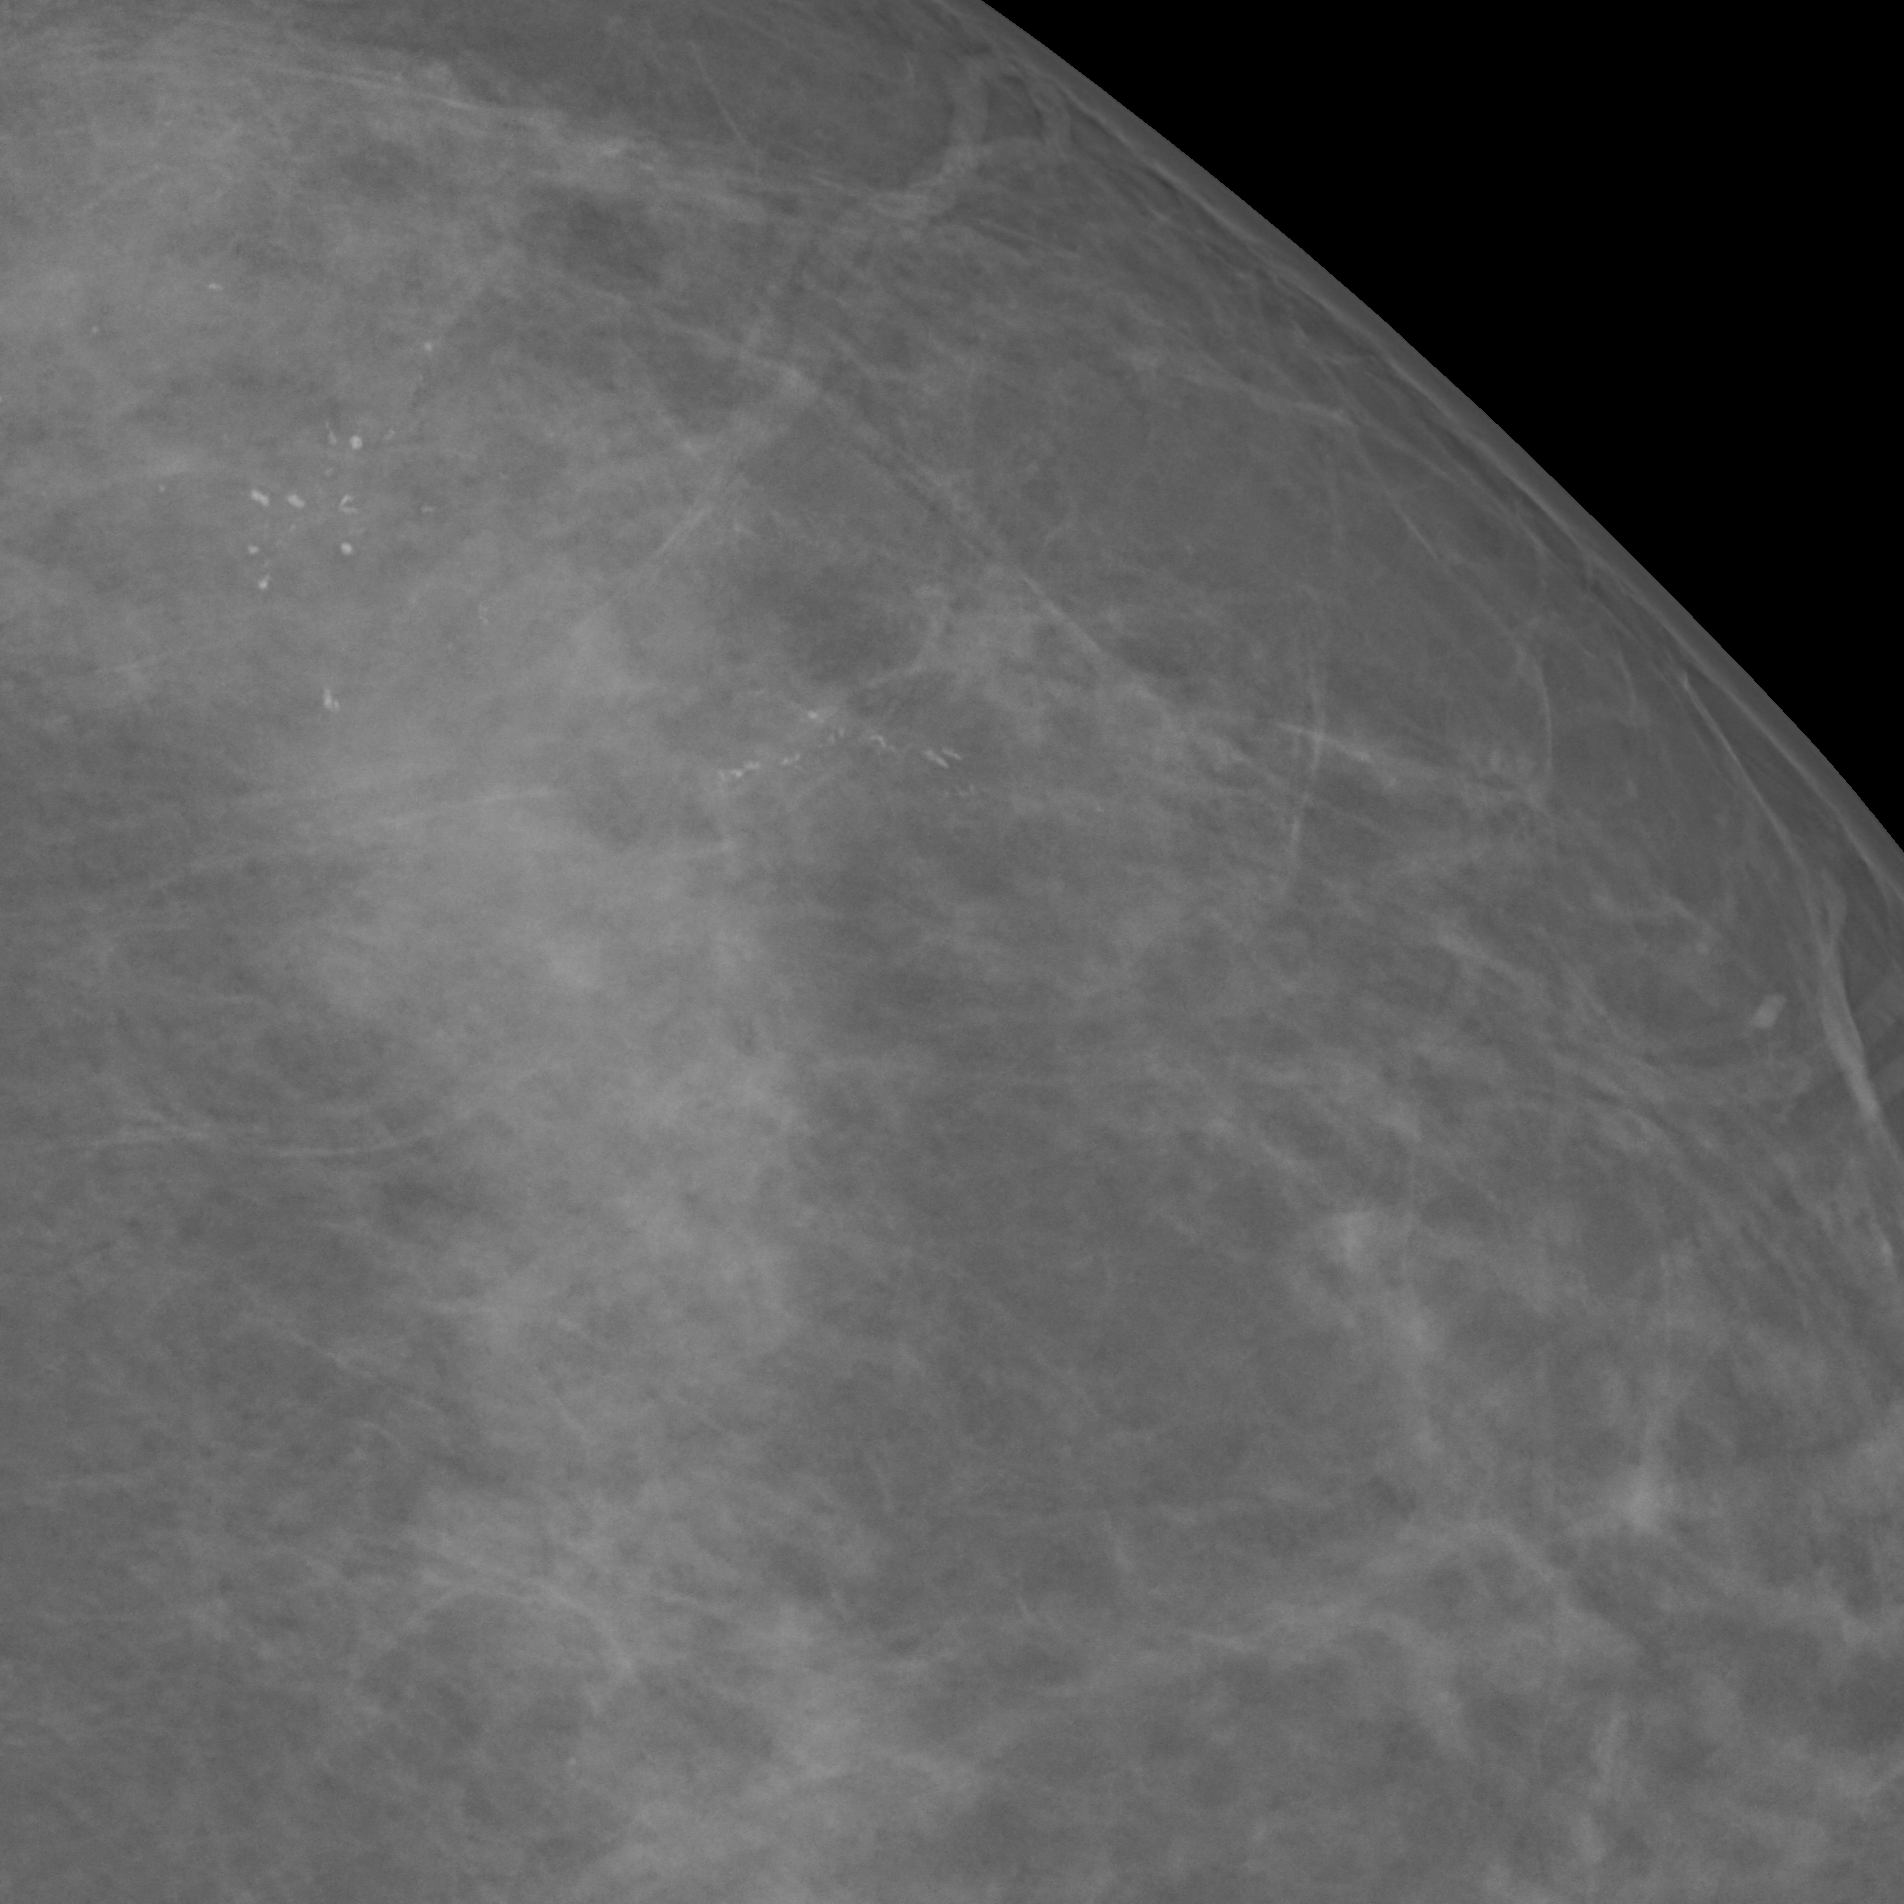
This image is cropped from a mammogram.
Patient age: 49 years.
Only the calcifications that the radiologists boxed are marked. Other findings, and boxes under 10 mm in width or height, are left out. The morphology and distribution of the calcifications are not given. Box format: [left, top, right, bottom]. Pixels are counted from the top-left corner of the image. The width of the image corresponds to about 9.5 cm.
{"finding": "calcifications", "boxes": [[69, 321, 1024, 840]], "box_sizes": ["48 x 26 mm"]}